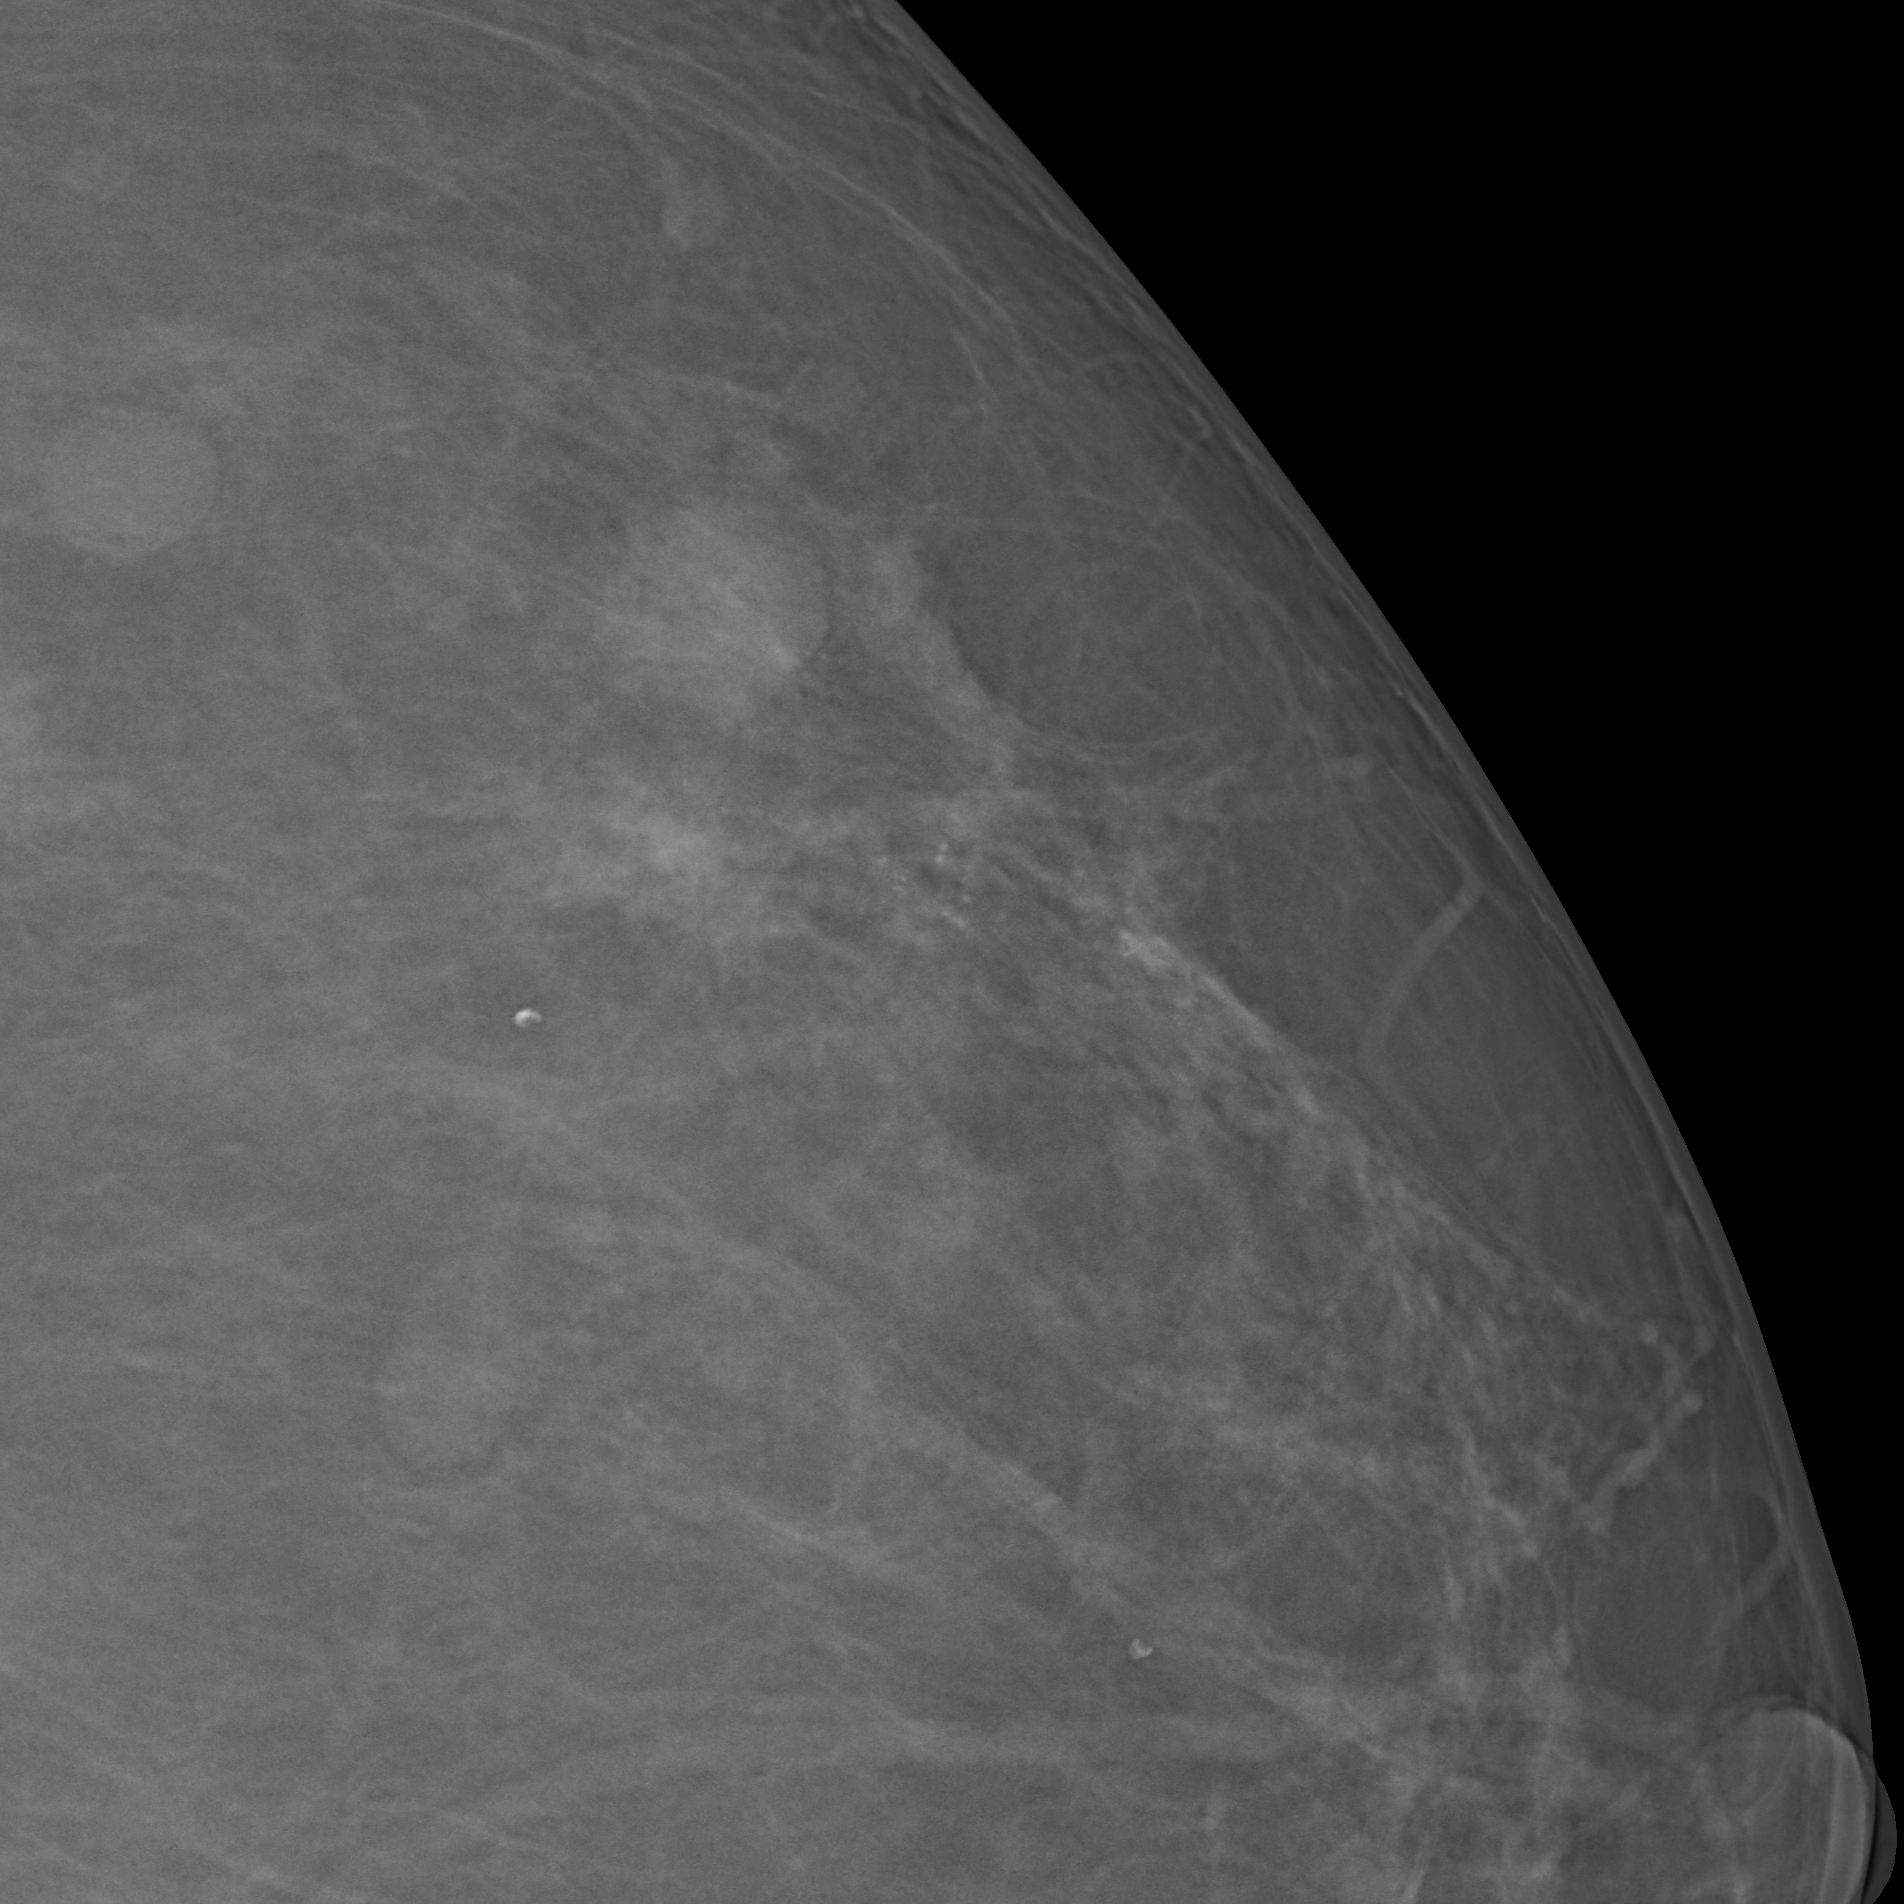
Part of a mammogram, cropped from the full view.
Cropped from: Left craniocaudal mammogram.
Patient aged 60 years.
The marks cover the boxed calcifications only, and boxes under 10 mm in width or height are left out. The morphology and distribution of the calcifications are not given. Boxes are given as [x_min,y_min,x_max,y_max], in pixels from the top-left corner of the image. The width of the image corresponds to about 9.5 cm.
In the image, one box marks microcalcifications, at [524,687,1031,1020].
The box measures about 25 x 17 mm (width x height).